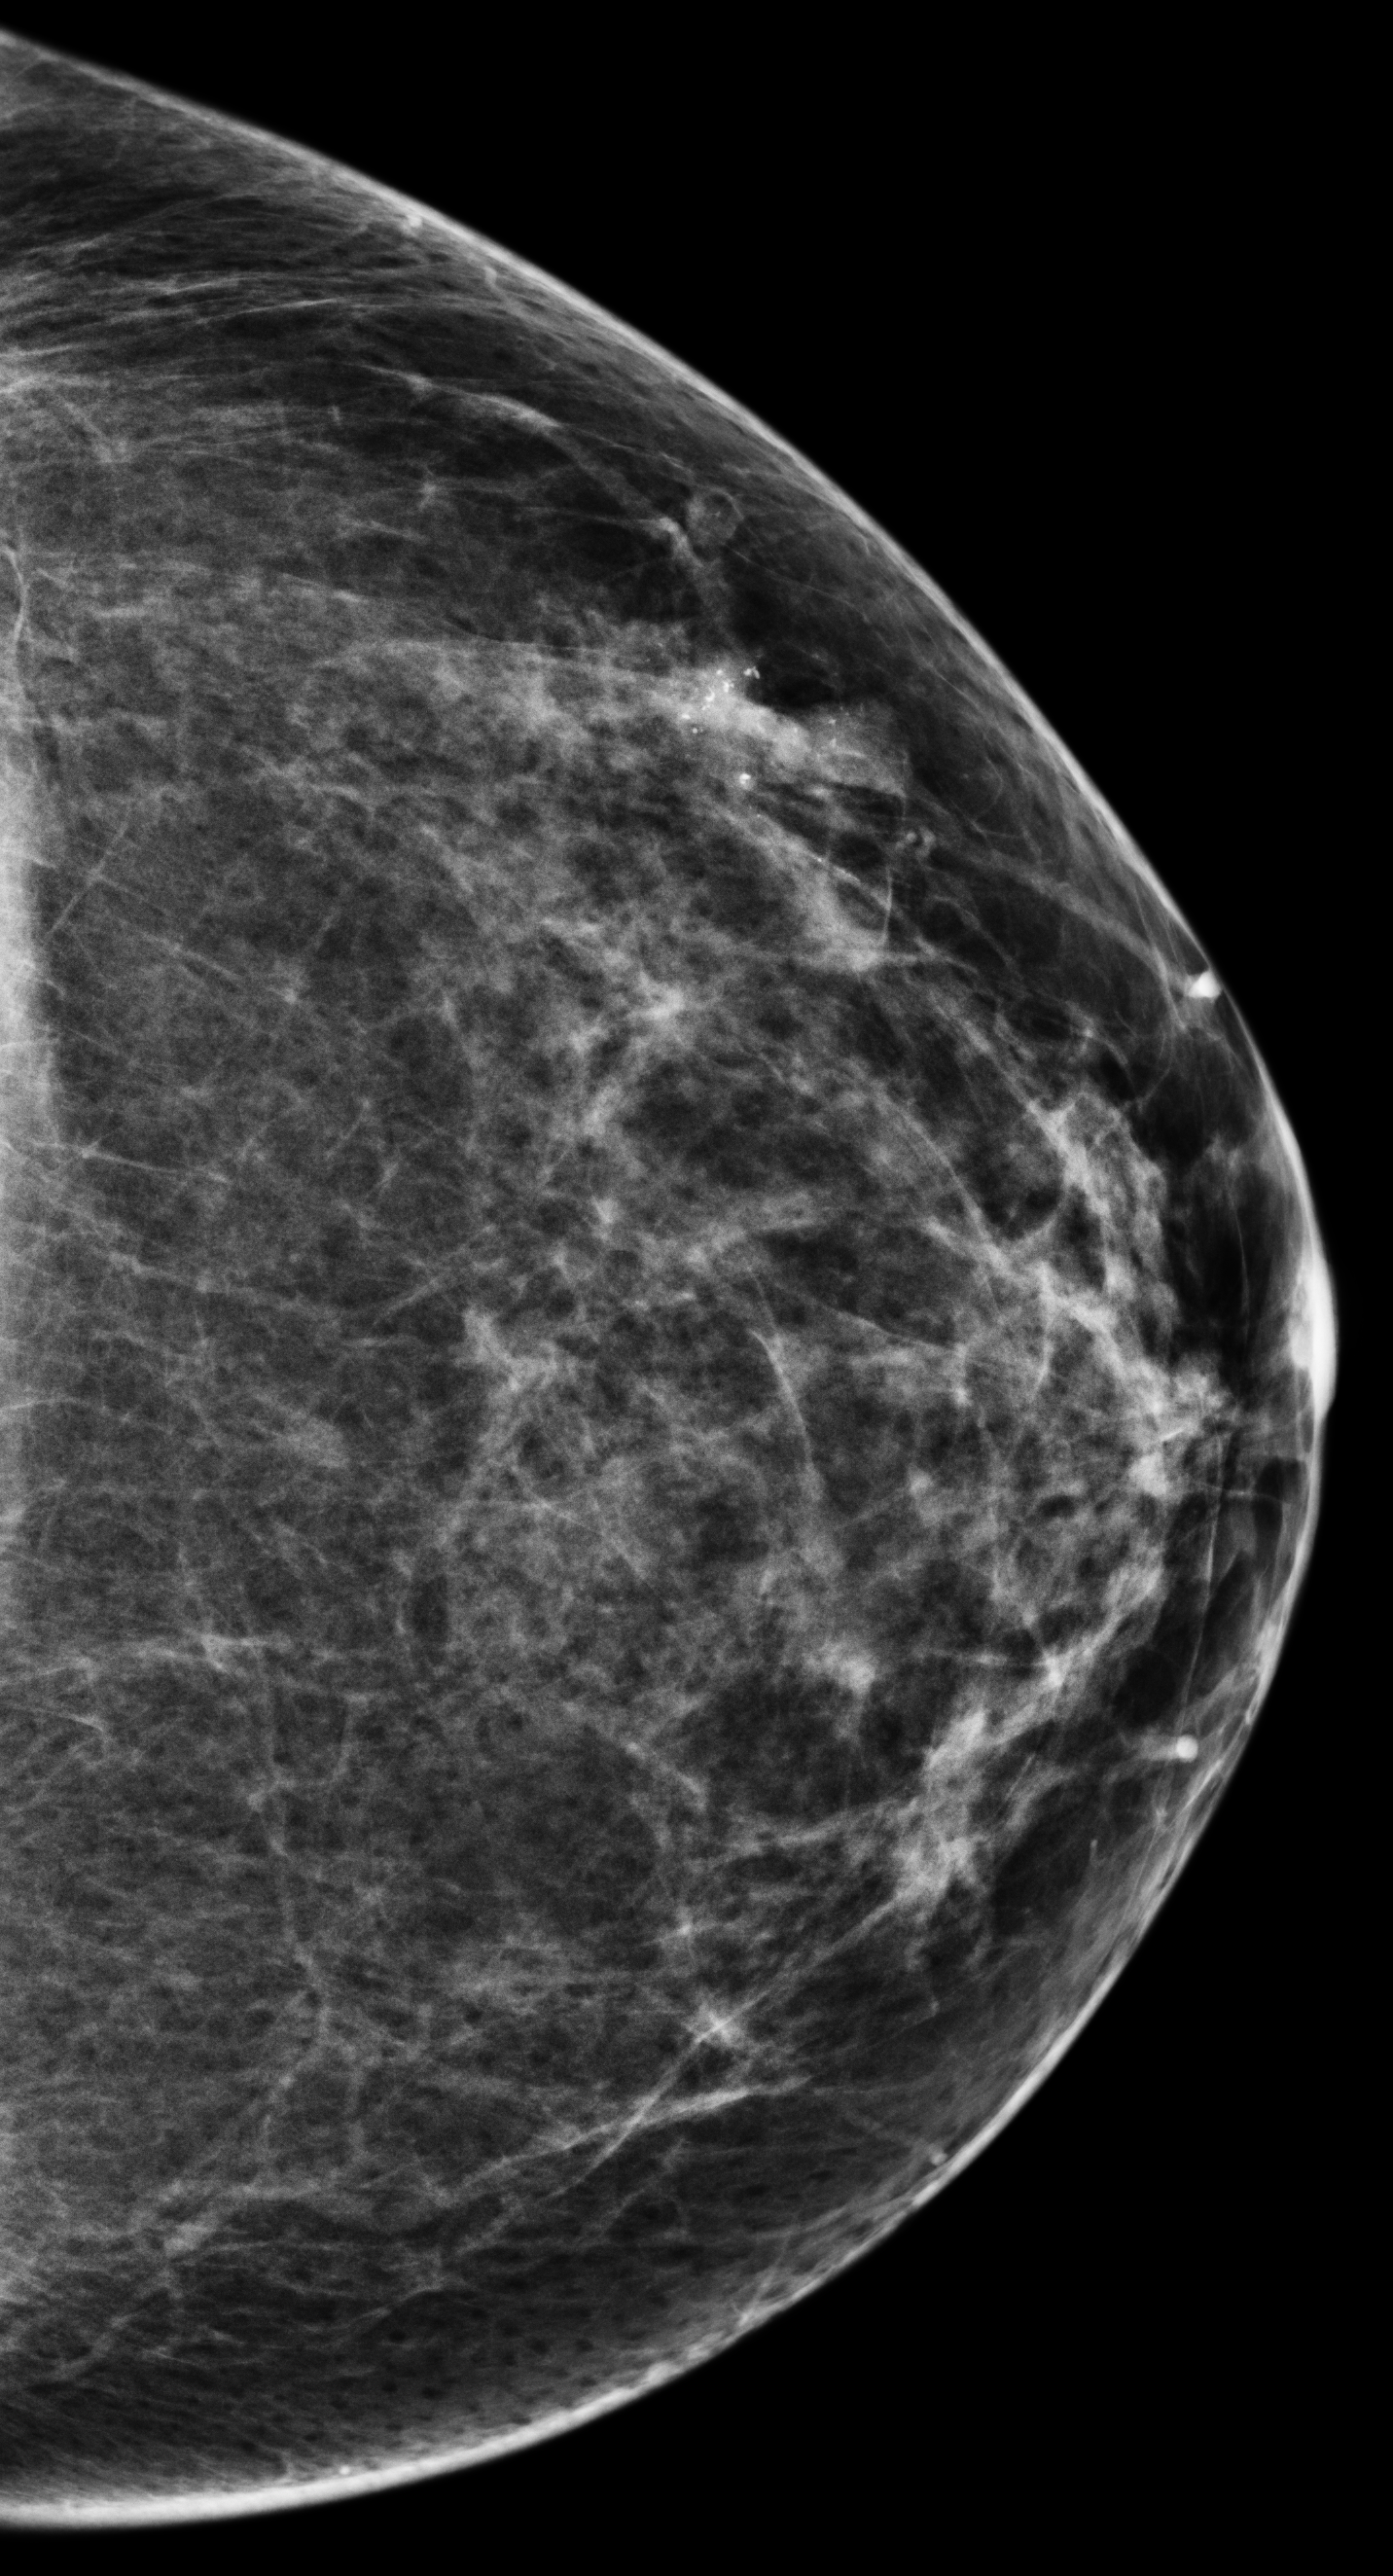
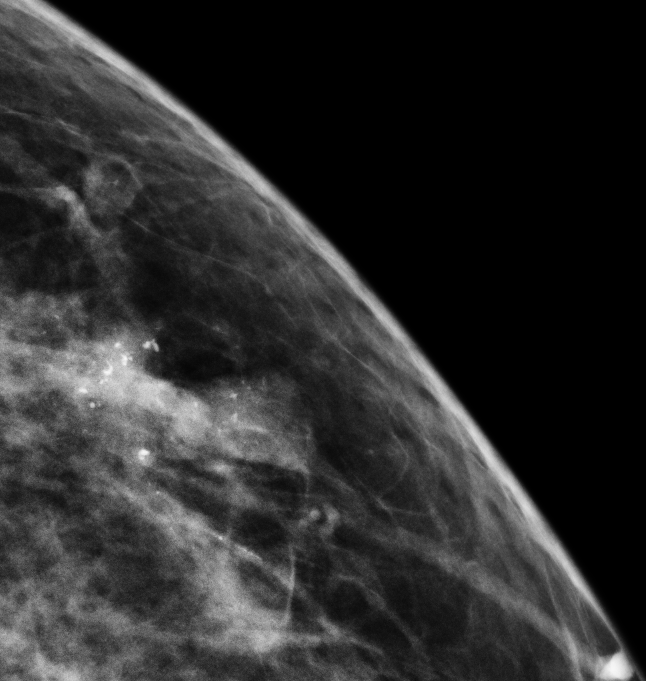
Left craniocaudal mammogram.
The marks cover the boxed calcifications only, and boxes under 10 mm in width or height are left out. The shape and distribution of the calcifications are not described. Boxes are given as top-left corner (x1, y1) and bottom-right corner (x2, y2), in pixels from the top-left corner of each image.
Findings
The radiologists marked microcalcifications in image 1: {"x1": 638, "y1": 578, "x2": 933, "y2": 873}.
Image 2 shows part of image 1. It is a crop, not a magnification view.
Marked in image 2: microcalcifications, at {"x1": 34, "y1": 248, "x2": 337, "y2": 551}.